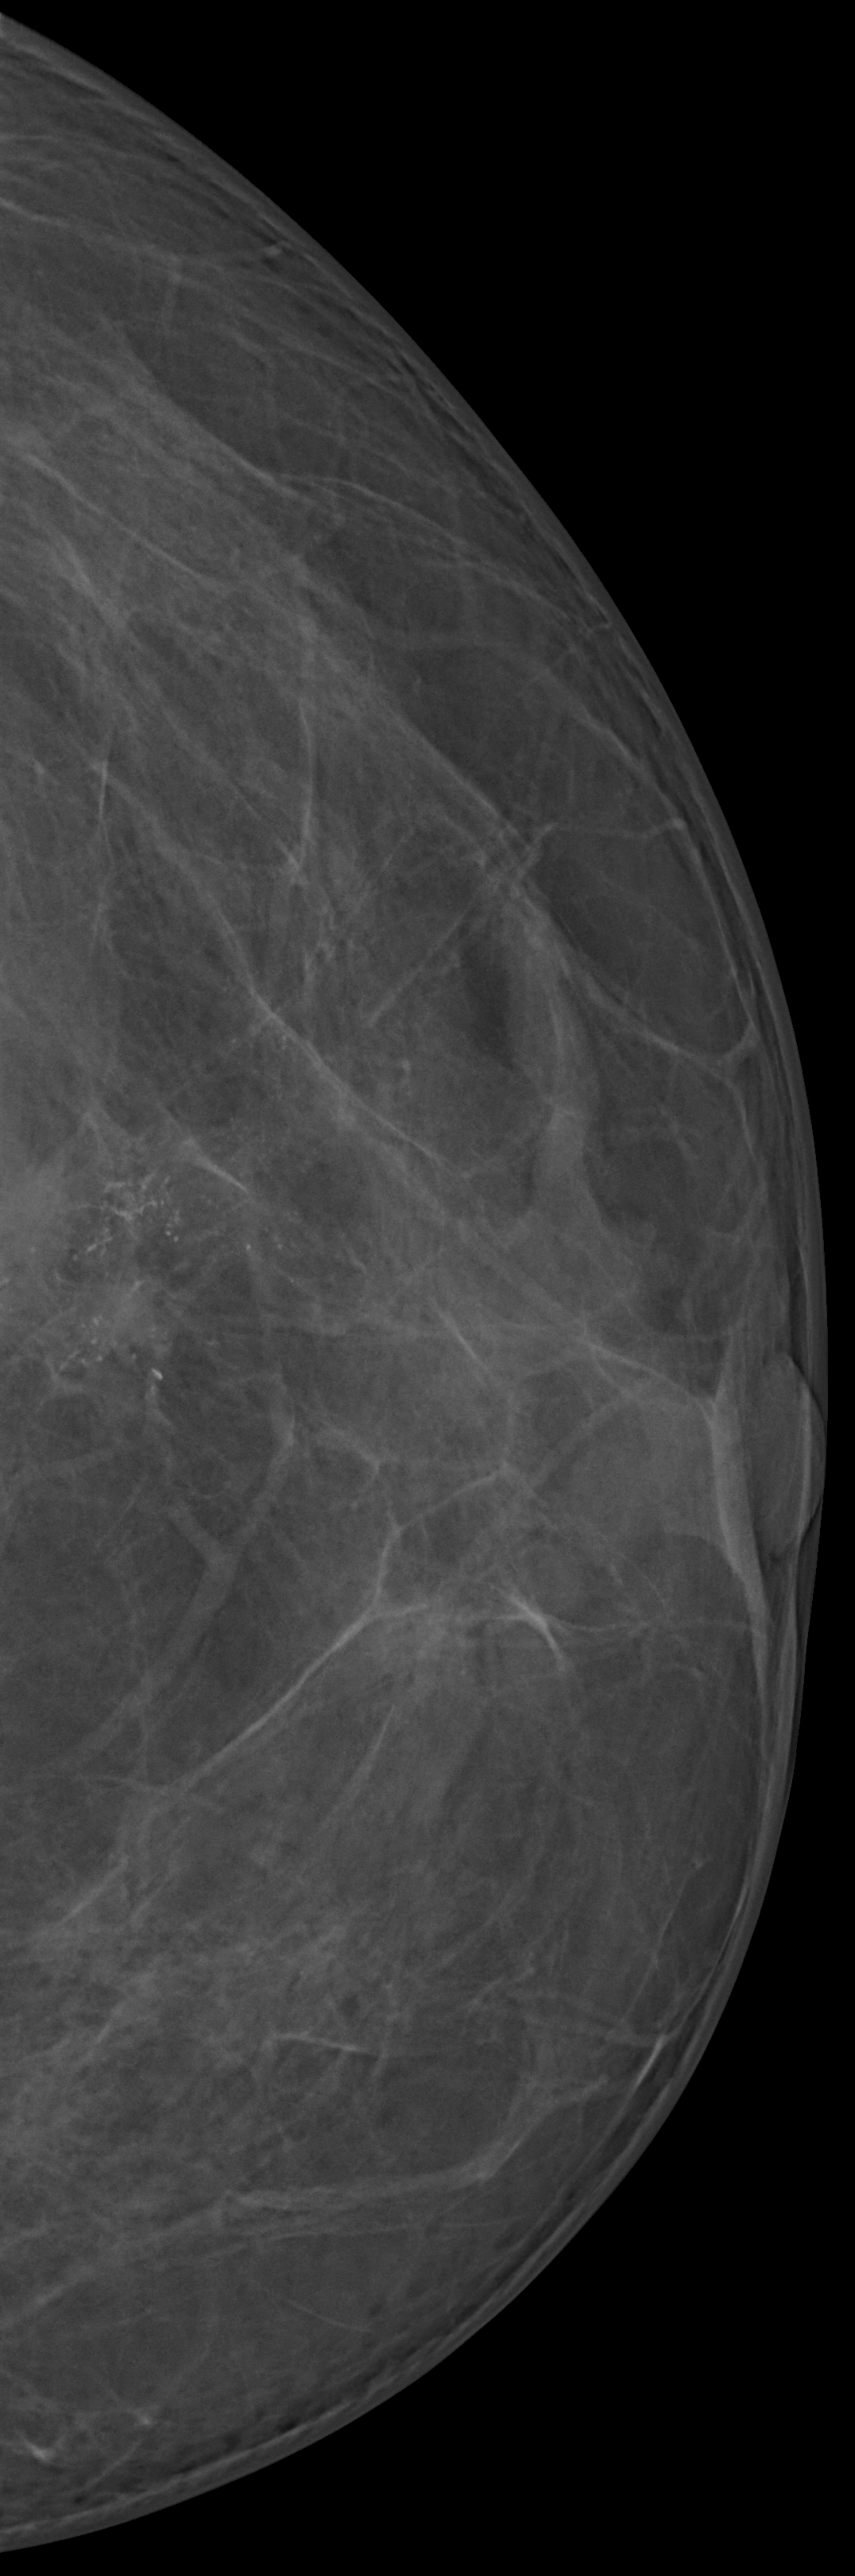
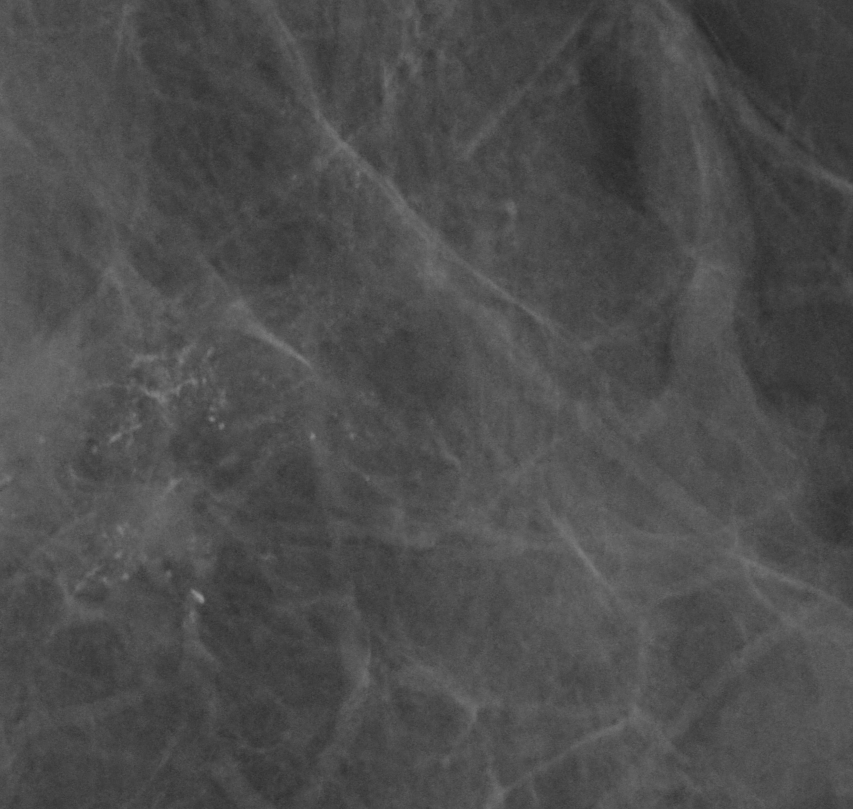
Examination: mammography. Left breast, craniocaudal view.
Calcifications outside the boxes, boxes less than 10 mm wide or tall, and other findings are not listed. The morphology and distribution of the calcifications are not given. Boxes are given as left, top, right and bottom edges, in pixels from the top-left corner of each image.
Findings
The radiologists marked calcifications in image 1: {"left": 11, "top": 1140, "right": 238, "bottom": 1398}.
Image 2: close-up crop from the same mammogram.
In image 2, the box around the marked calcifications lies at {"left": 14, "top": 302, "right": 300, "bottom": 626}.